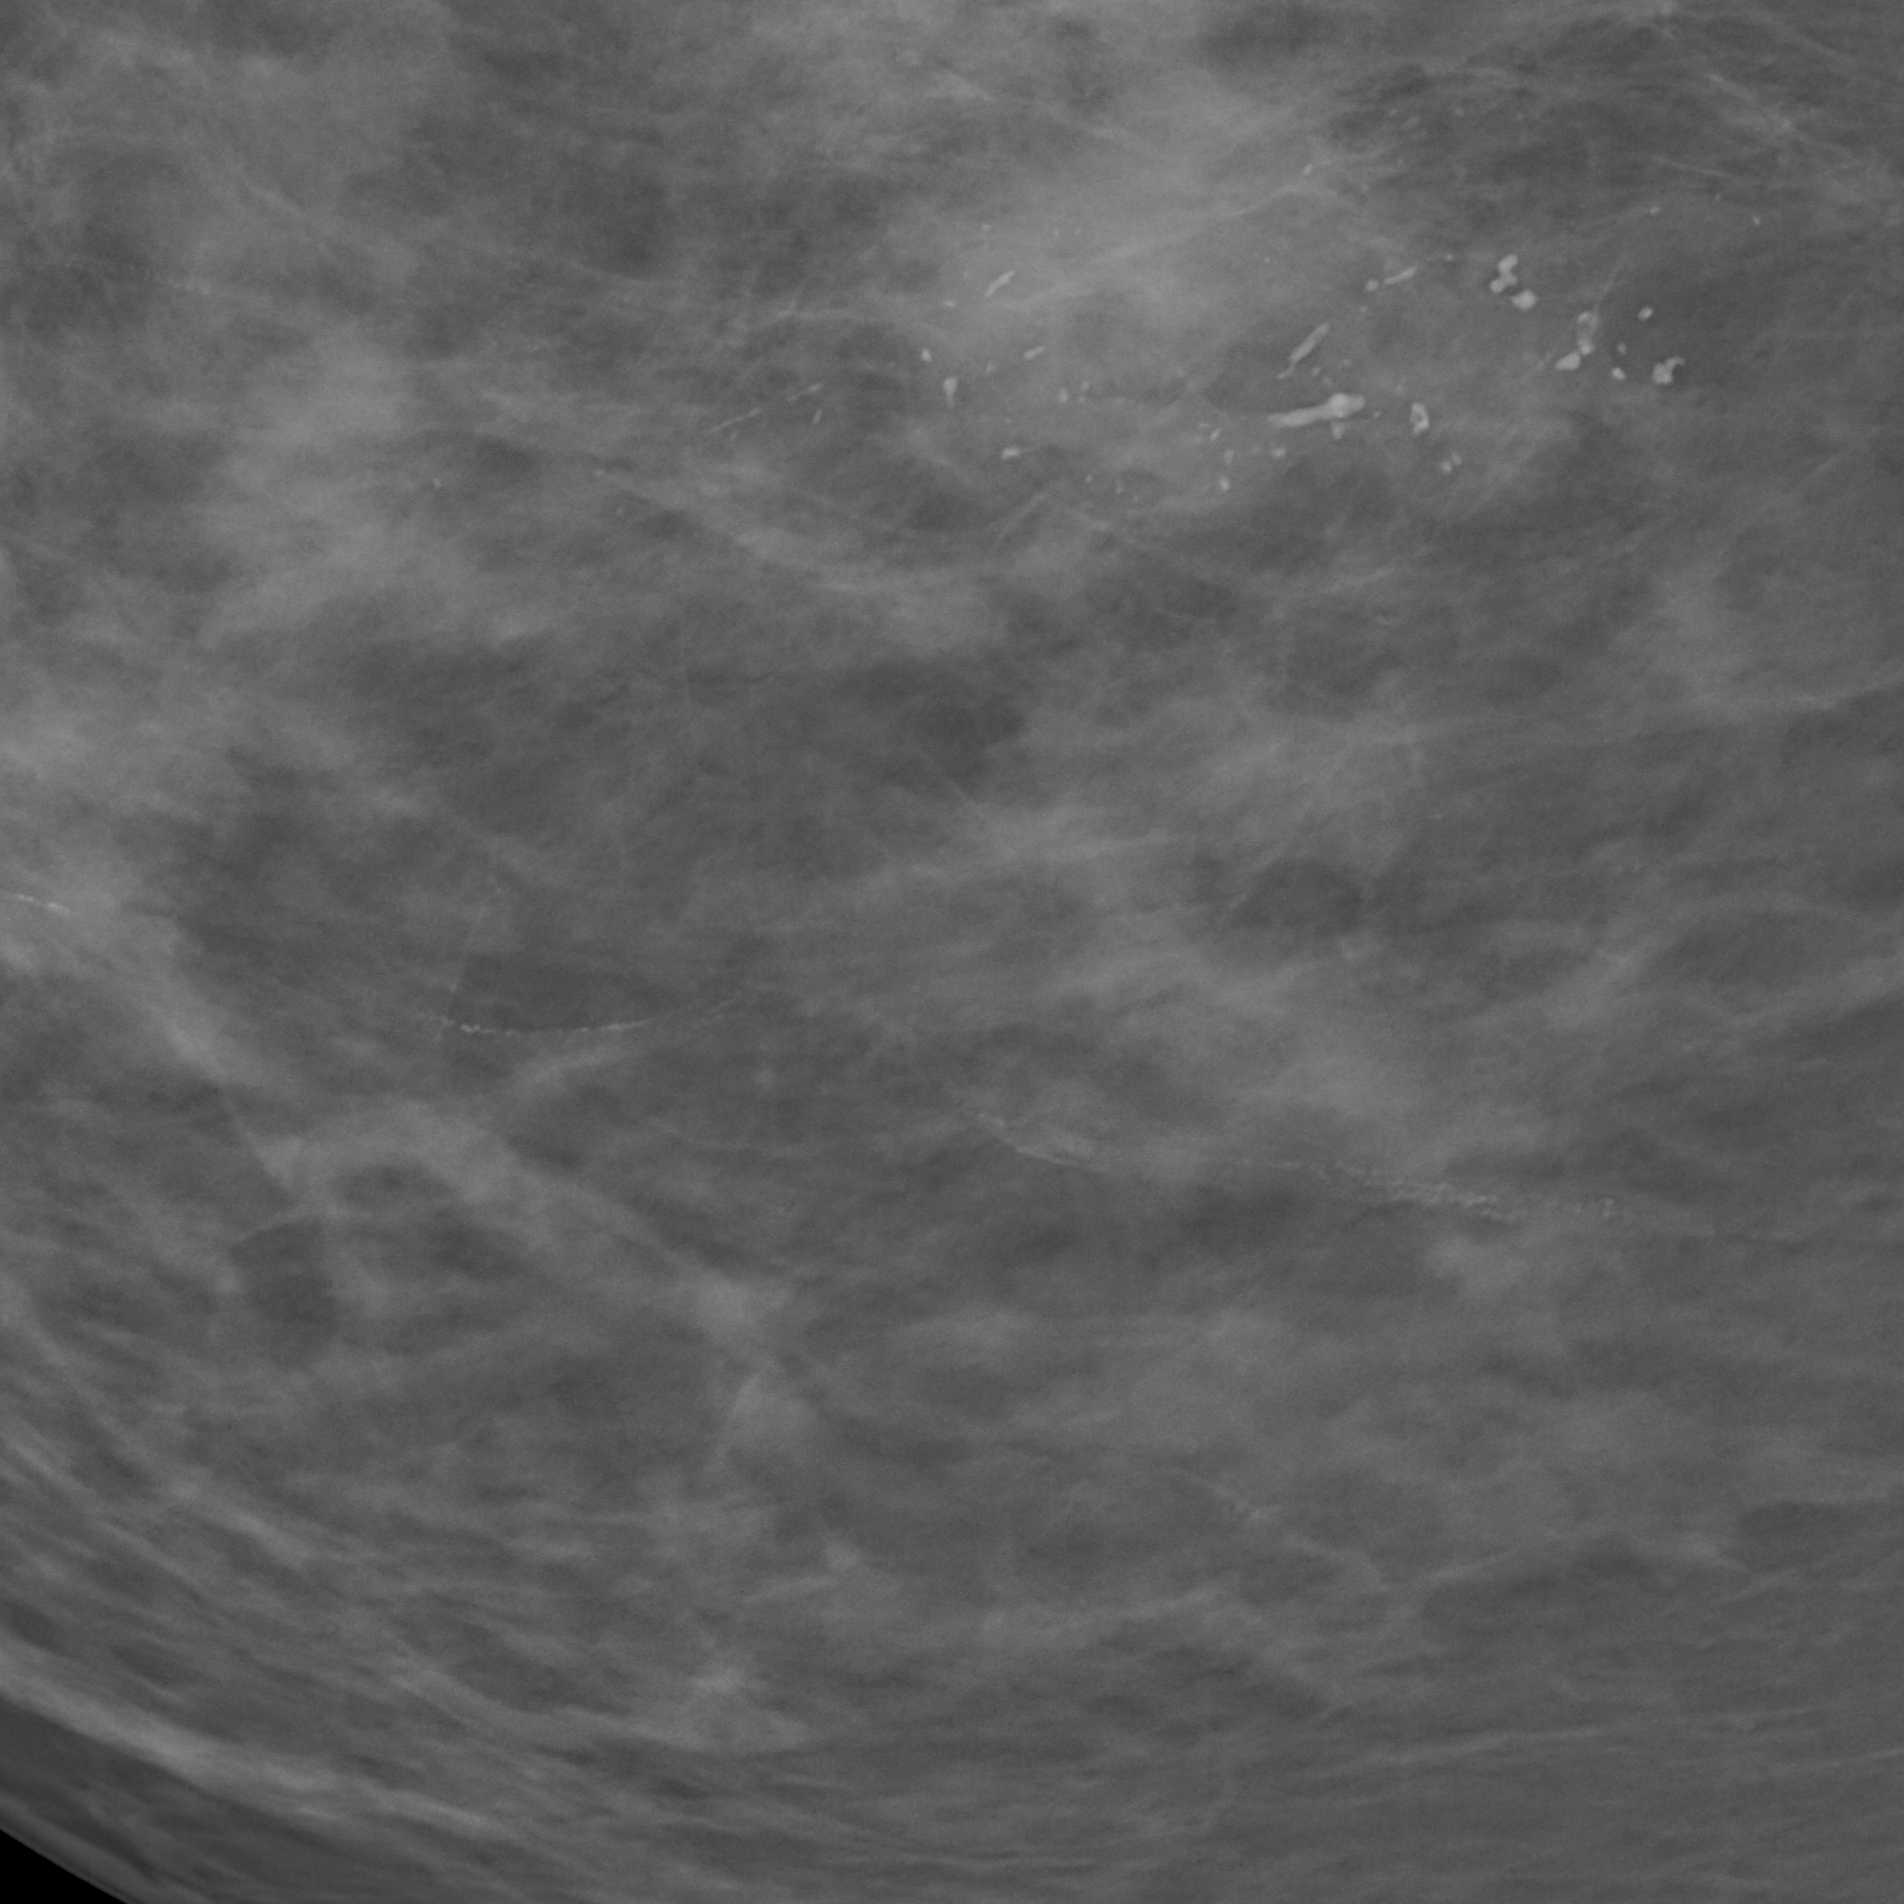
Part of a mammogram, cropped from the full view.
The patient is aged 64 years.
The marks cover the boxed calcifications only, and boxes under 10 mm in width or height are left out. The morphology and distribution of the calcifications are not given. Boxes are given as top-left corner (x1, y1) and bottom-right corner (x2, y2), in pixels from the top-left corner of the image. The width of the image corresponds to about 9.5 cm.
The radiologists marked microcalcifications: (x1=673, y1=103, x2=1758, y2=609).
The box measures about 54 x 25 mm (width x height).